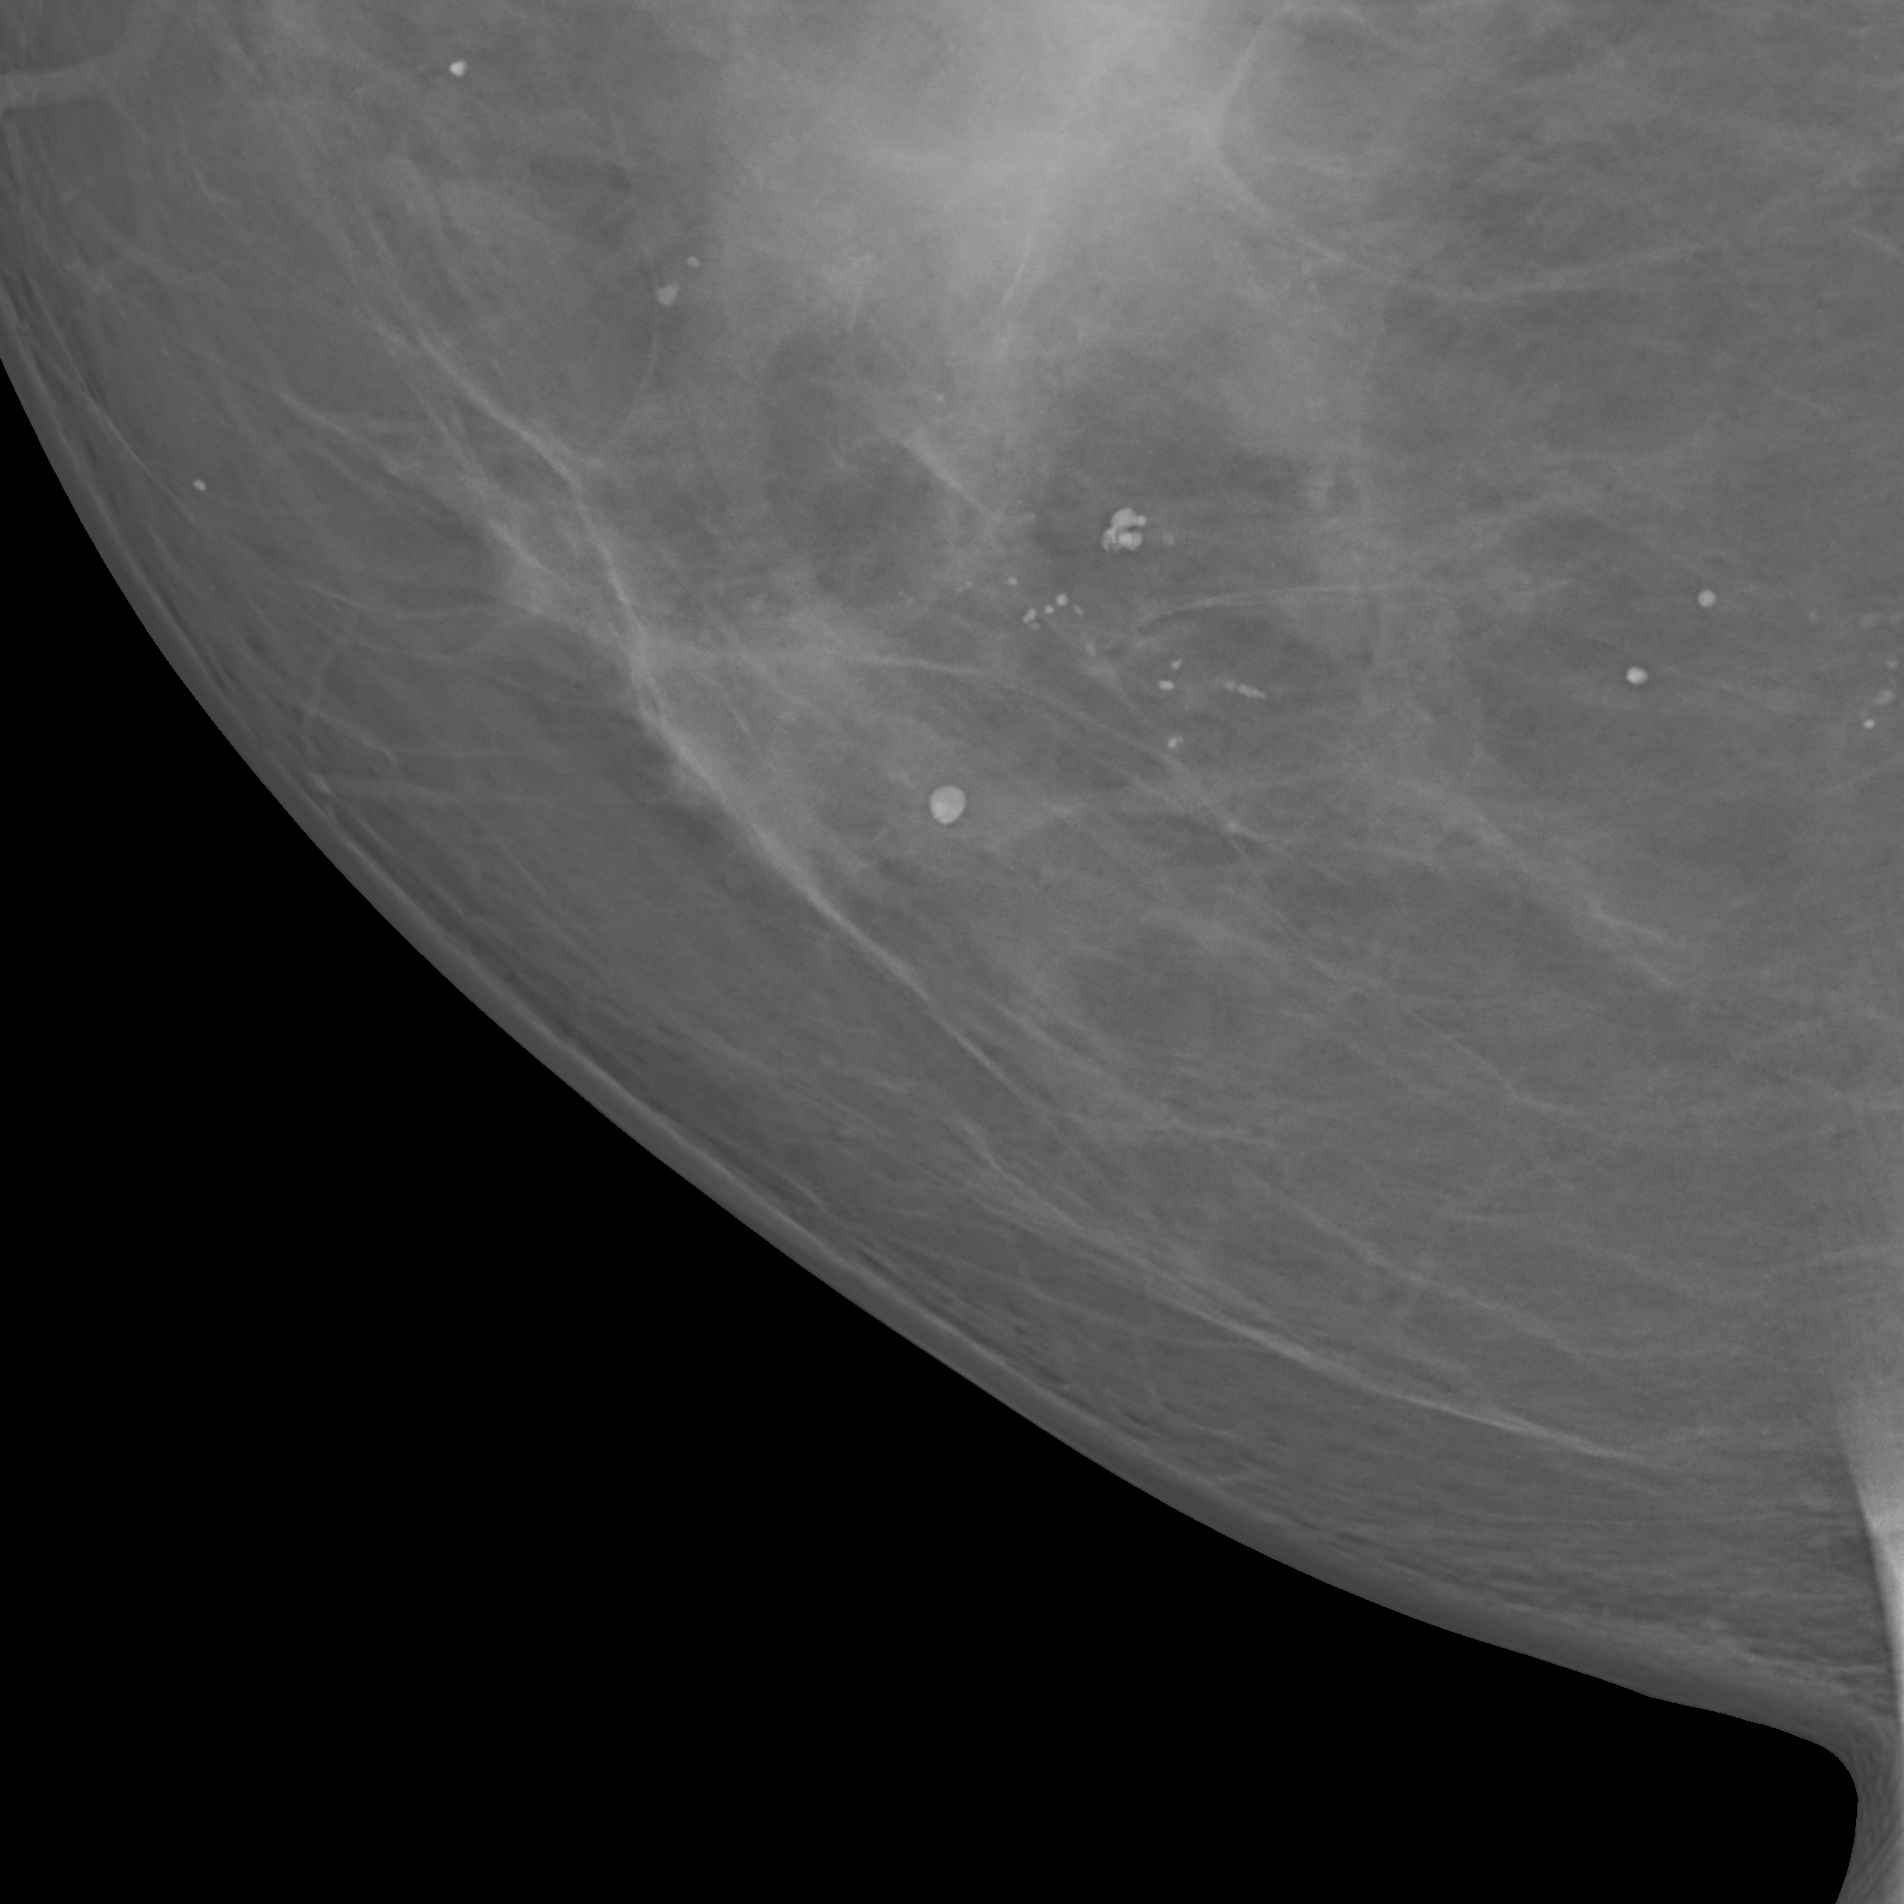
Cropped detail of a digital mammogram.
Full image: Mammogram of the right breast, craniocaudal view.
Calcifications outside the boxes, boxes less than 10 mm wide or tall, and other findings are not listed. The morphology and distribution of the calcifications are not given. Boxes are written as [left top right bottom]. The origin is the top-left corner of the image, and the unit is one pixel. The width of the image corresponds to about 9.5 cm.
Marked: calcifications, at [889 244 1904 779].
The box measures about 51 x 27 mm (width x height).